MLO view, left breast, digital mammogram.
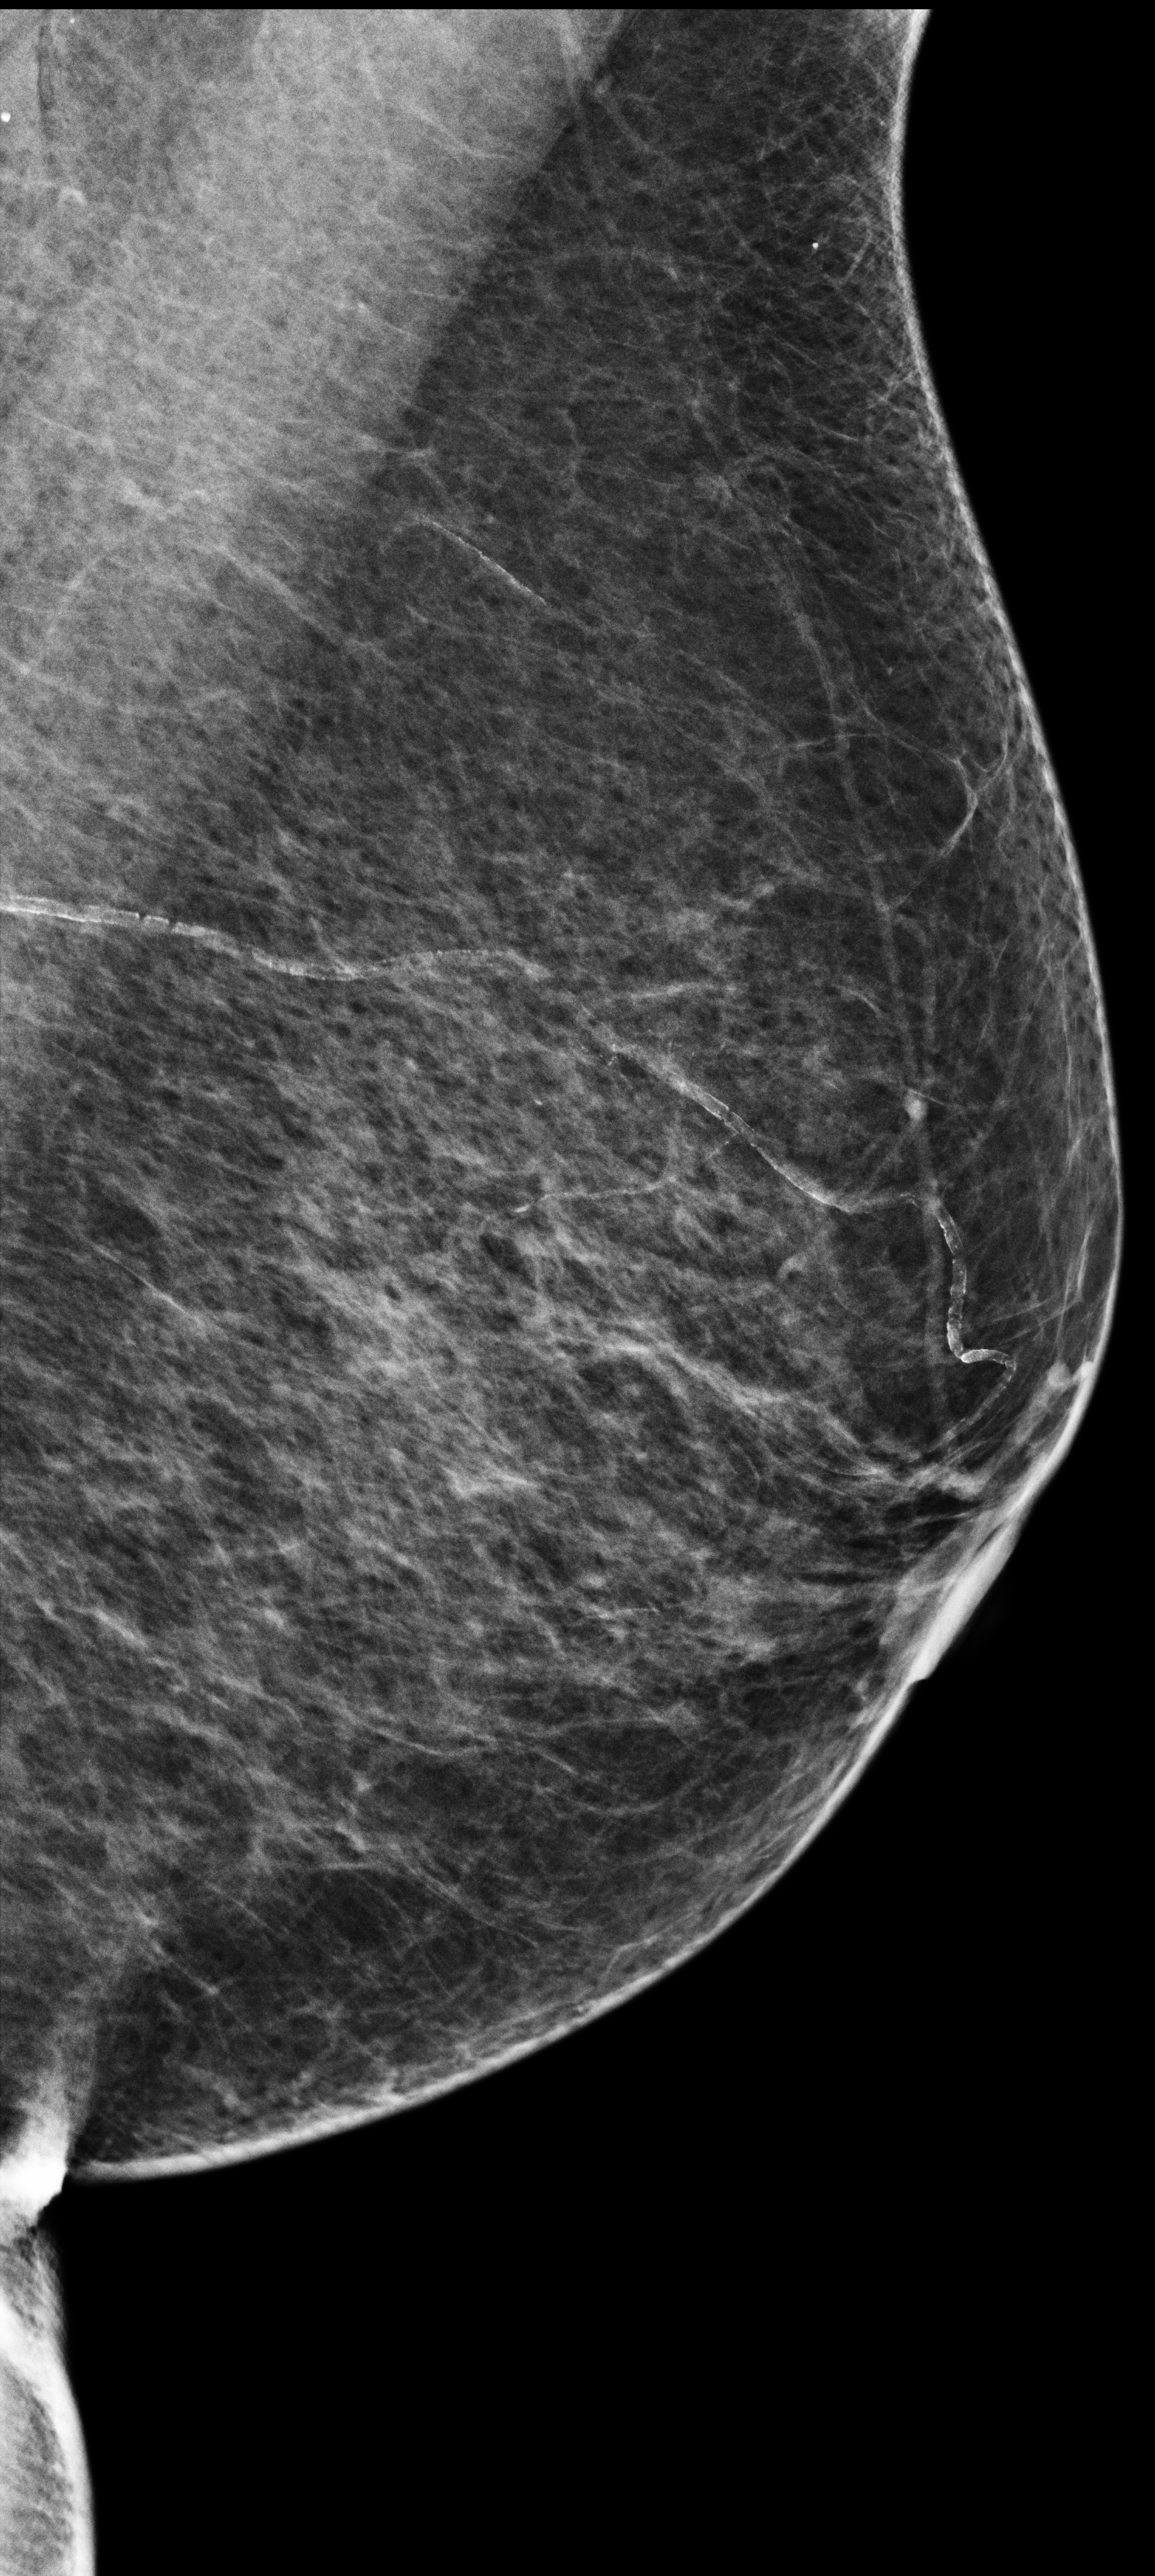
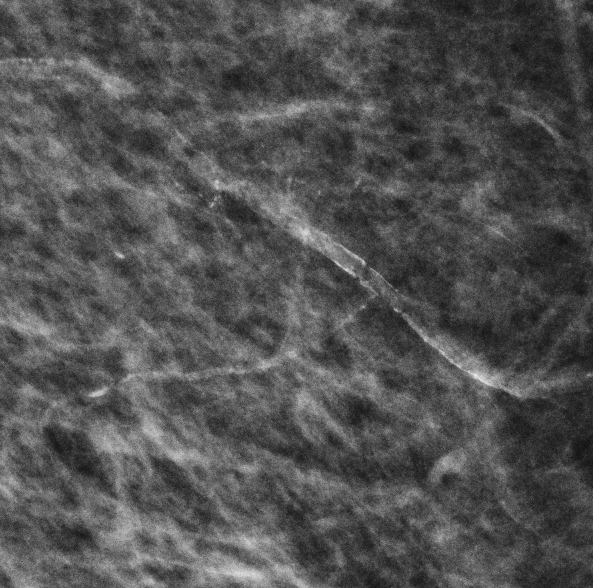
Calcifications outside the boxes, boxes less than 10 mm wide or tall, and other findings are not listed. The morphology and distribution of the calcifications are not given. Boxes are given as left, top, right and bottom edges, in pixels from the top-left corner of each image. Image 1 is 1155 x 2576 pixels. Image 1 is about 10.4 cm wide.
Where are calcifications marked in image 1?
Microcalcifications are marked in image 1 (one box): {"left": 580, "top": 992, "right": 740, "bottom": 1119}.
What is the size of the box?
The box measures about 14 x 11 mm (width x height).
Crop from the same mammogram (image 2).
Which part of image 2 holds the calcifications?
Within this crop (image 2) the box around the marked calcifications lies at {"left": 173, "top": 113, "right": 380, "bottom": 277}.